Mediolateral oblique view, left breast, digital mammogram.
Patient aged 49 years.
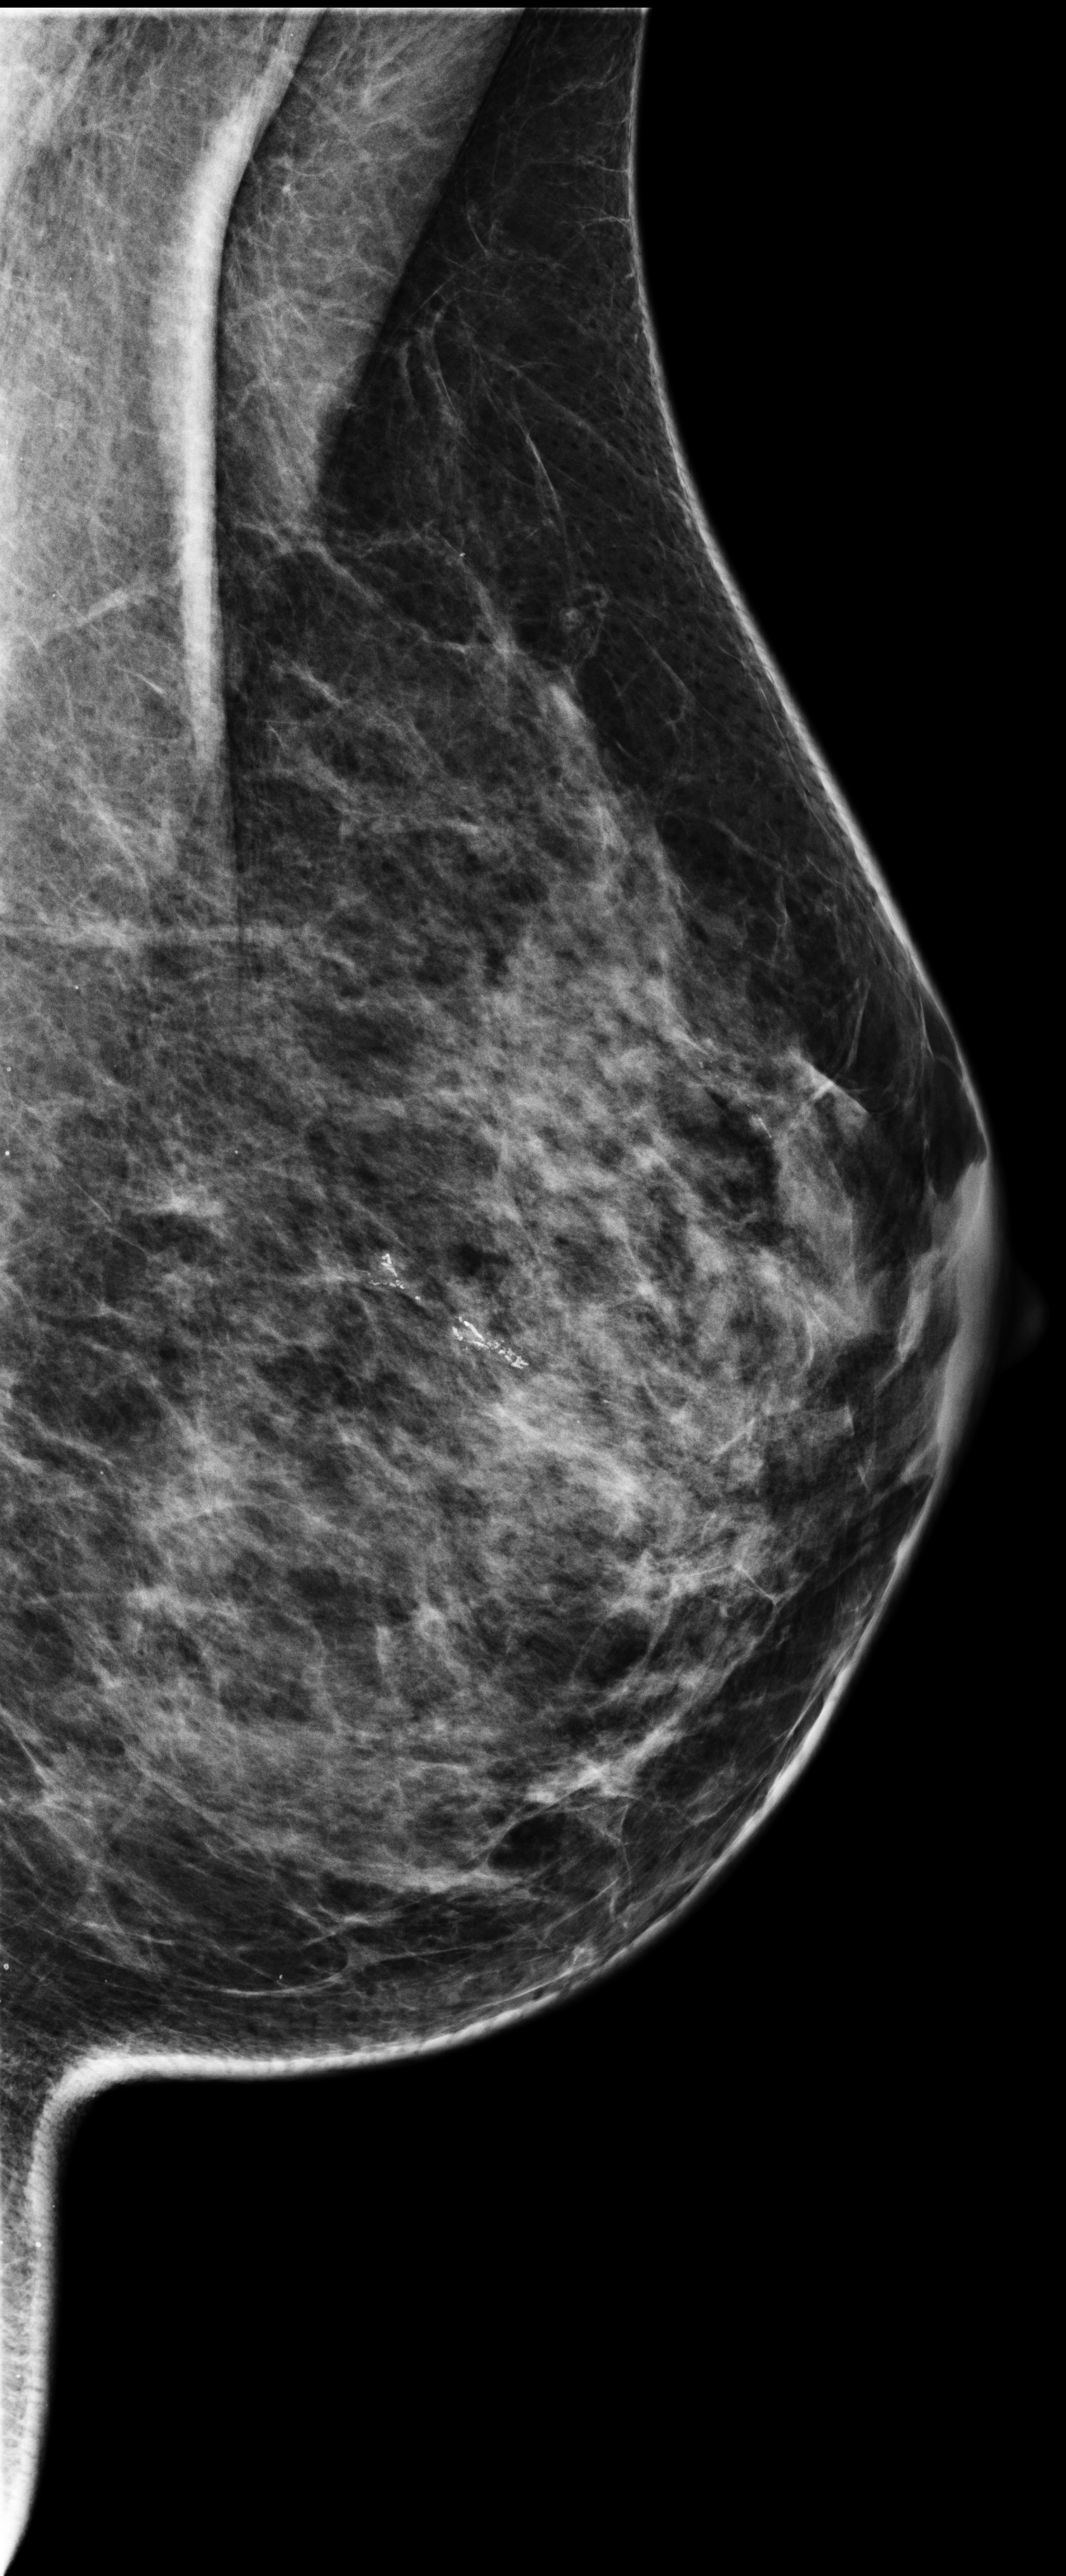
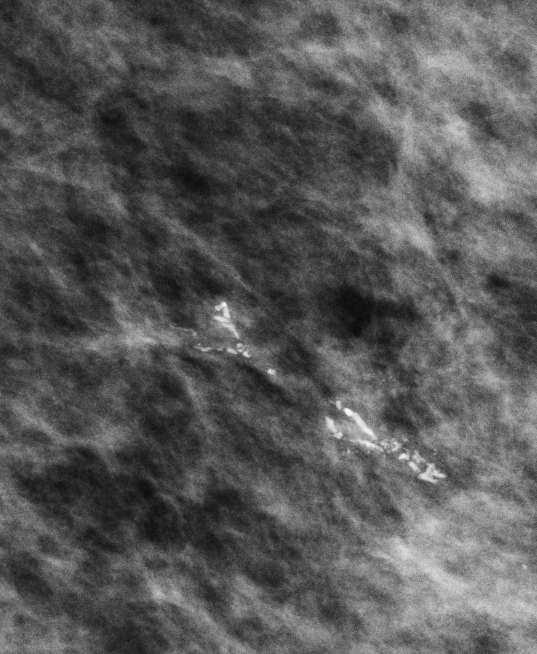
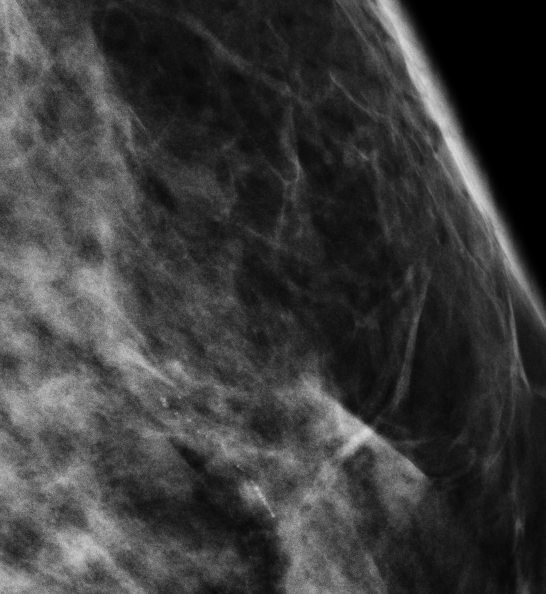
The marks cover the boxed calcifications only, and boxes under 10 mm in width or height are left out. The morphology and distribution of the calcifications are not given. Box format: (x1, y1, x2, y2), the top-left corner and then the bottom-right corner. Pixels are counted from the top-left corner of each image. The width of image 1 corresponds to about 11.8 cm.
Marked microcalcifications in image 1: (357, 1248, 541, 1374); (674, 1043, 796, 1140)
Box sizes (width x height): about 20 x 14 mm; 13 x 11 mm
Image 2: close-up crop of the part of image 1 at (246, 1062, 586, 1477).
Marked microcalcifications in image 2: (176, 293, 466, 491)
Image 2 contains the first of the boxes listed for image 1.
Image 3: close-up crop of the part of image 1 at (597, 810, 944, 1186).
Marked microcalcifications in image 3: (122, 368, 314, 521)
Image 3 contains the second of the boxes listed for image 1.